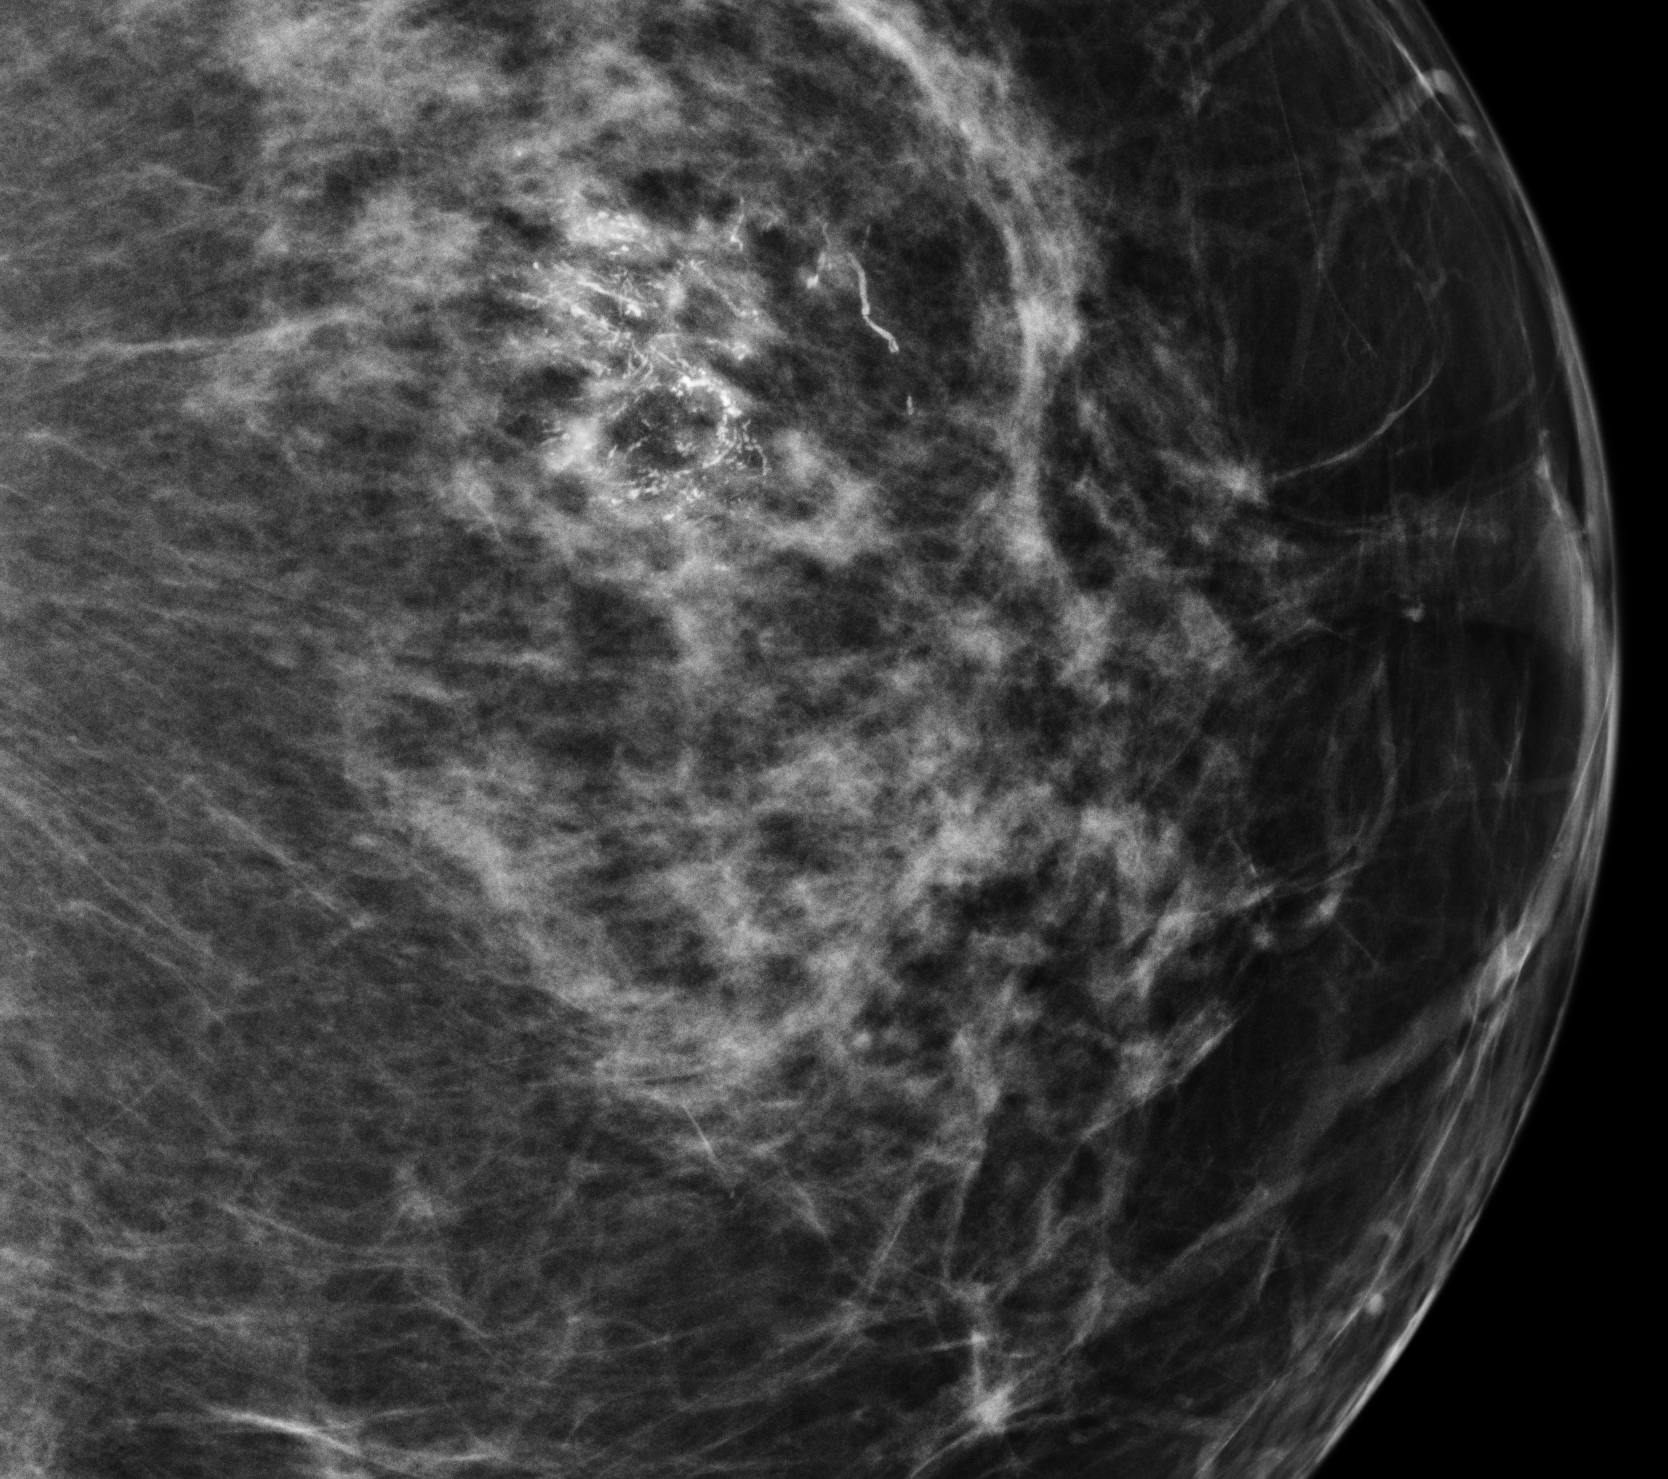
This image is cropped from a mammogram.
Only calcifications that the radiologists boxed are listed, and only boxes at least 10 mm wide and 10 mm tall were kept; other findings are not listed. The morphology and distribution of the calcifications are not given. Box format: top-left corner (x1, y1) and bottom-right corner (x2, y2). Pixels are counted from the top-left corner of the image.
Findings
The radiologists marked microcalcifications: {"x1": 459, "y1": 183, "x2": 911, "y2": 597}.